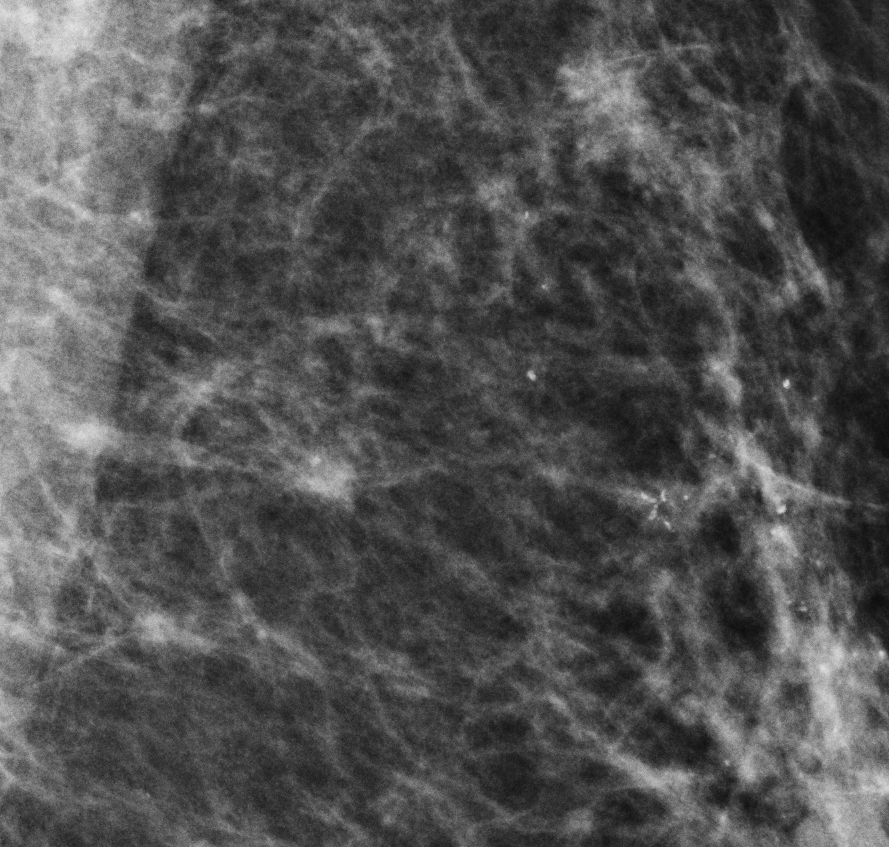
Close-up crop from a mammogram.
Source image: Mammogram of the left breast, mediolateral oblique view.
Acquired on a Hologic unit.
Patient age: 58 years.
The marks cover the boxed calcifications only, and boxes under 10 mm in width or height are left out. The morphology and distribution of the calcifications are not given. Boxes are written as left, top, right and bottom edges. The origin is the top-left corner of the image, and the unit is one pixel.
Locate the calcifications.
Marked: microcalcifications, at {"left": 625, "top": 369, "right": 849, "bottom": 637}.